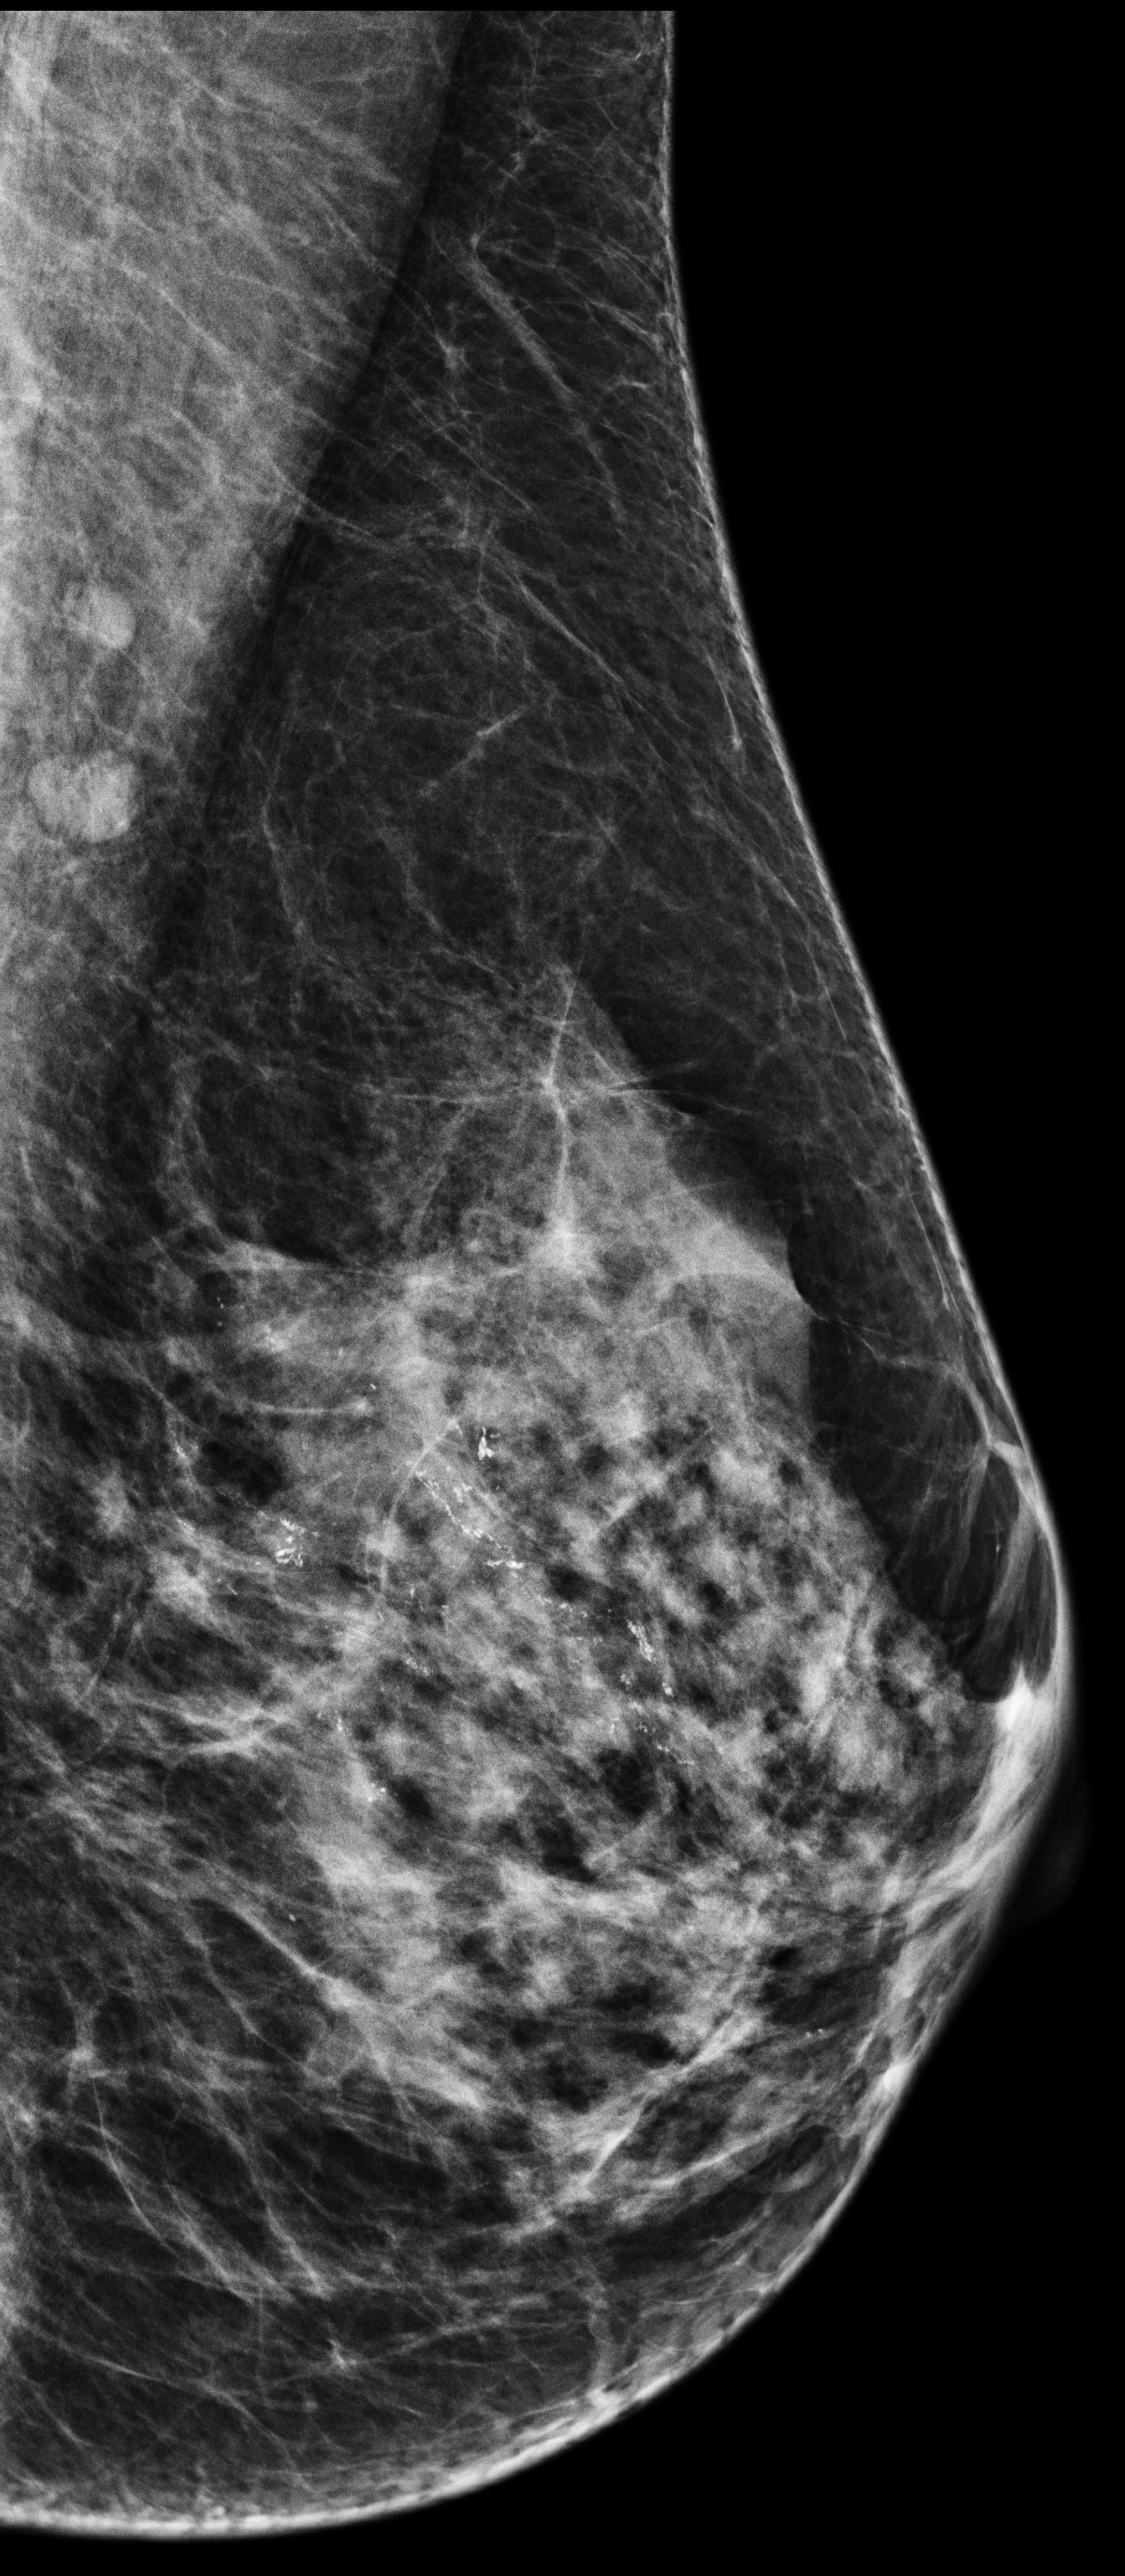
Mediolateral oblique view, left breast, digital mammogram.
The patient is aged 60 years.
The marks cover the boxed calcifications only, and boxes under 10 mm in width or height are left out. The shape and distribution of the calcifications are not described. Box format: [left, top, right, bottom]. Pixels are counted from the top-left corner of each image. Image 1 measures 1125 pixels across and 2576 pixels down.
Marked calcifications in image 1: [547, 1594, 740, 1769]
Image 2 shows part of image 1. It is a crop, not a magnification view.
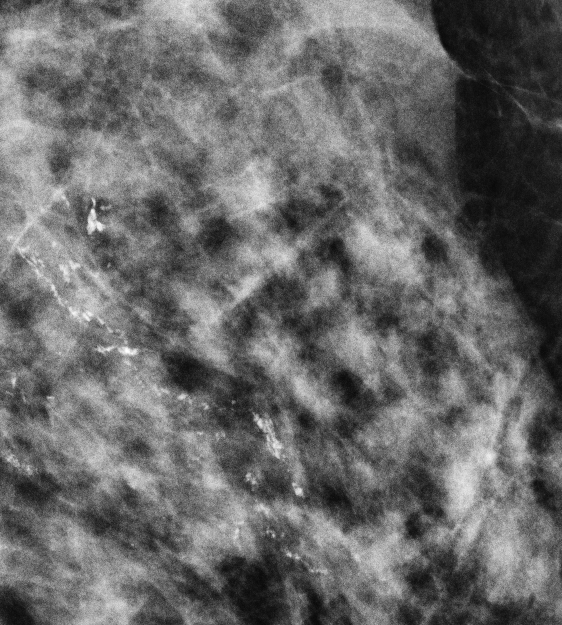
Marked calcifications in image 2: [164, 384, 378, 579]